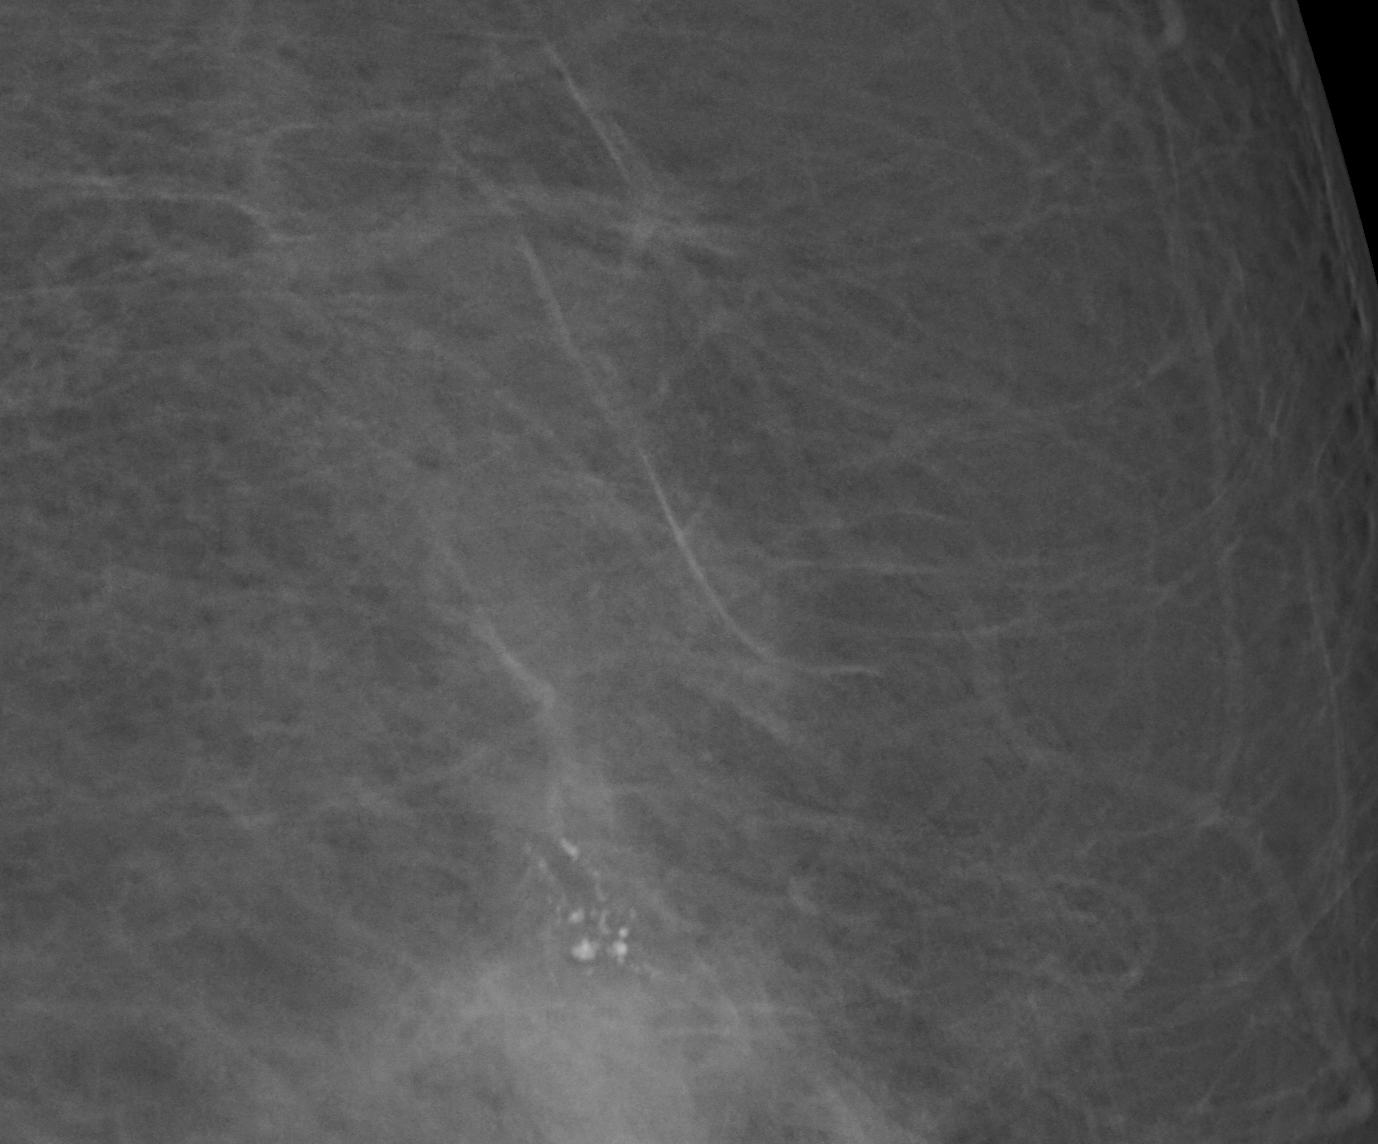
This image is cropped from a mammogram.
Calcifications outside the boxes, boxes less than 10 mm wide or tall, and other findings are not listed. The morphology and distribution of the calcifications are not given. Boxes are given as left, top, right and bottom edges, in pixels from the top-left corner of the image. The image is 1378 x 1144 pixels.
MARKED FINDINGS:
In the image, one box marks calcifications, at (left=492, top=818, right=693, bottom=1022).